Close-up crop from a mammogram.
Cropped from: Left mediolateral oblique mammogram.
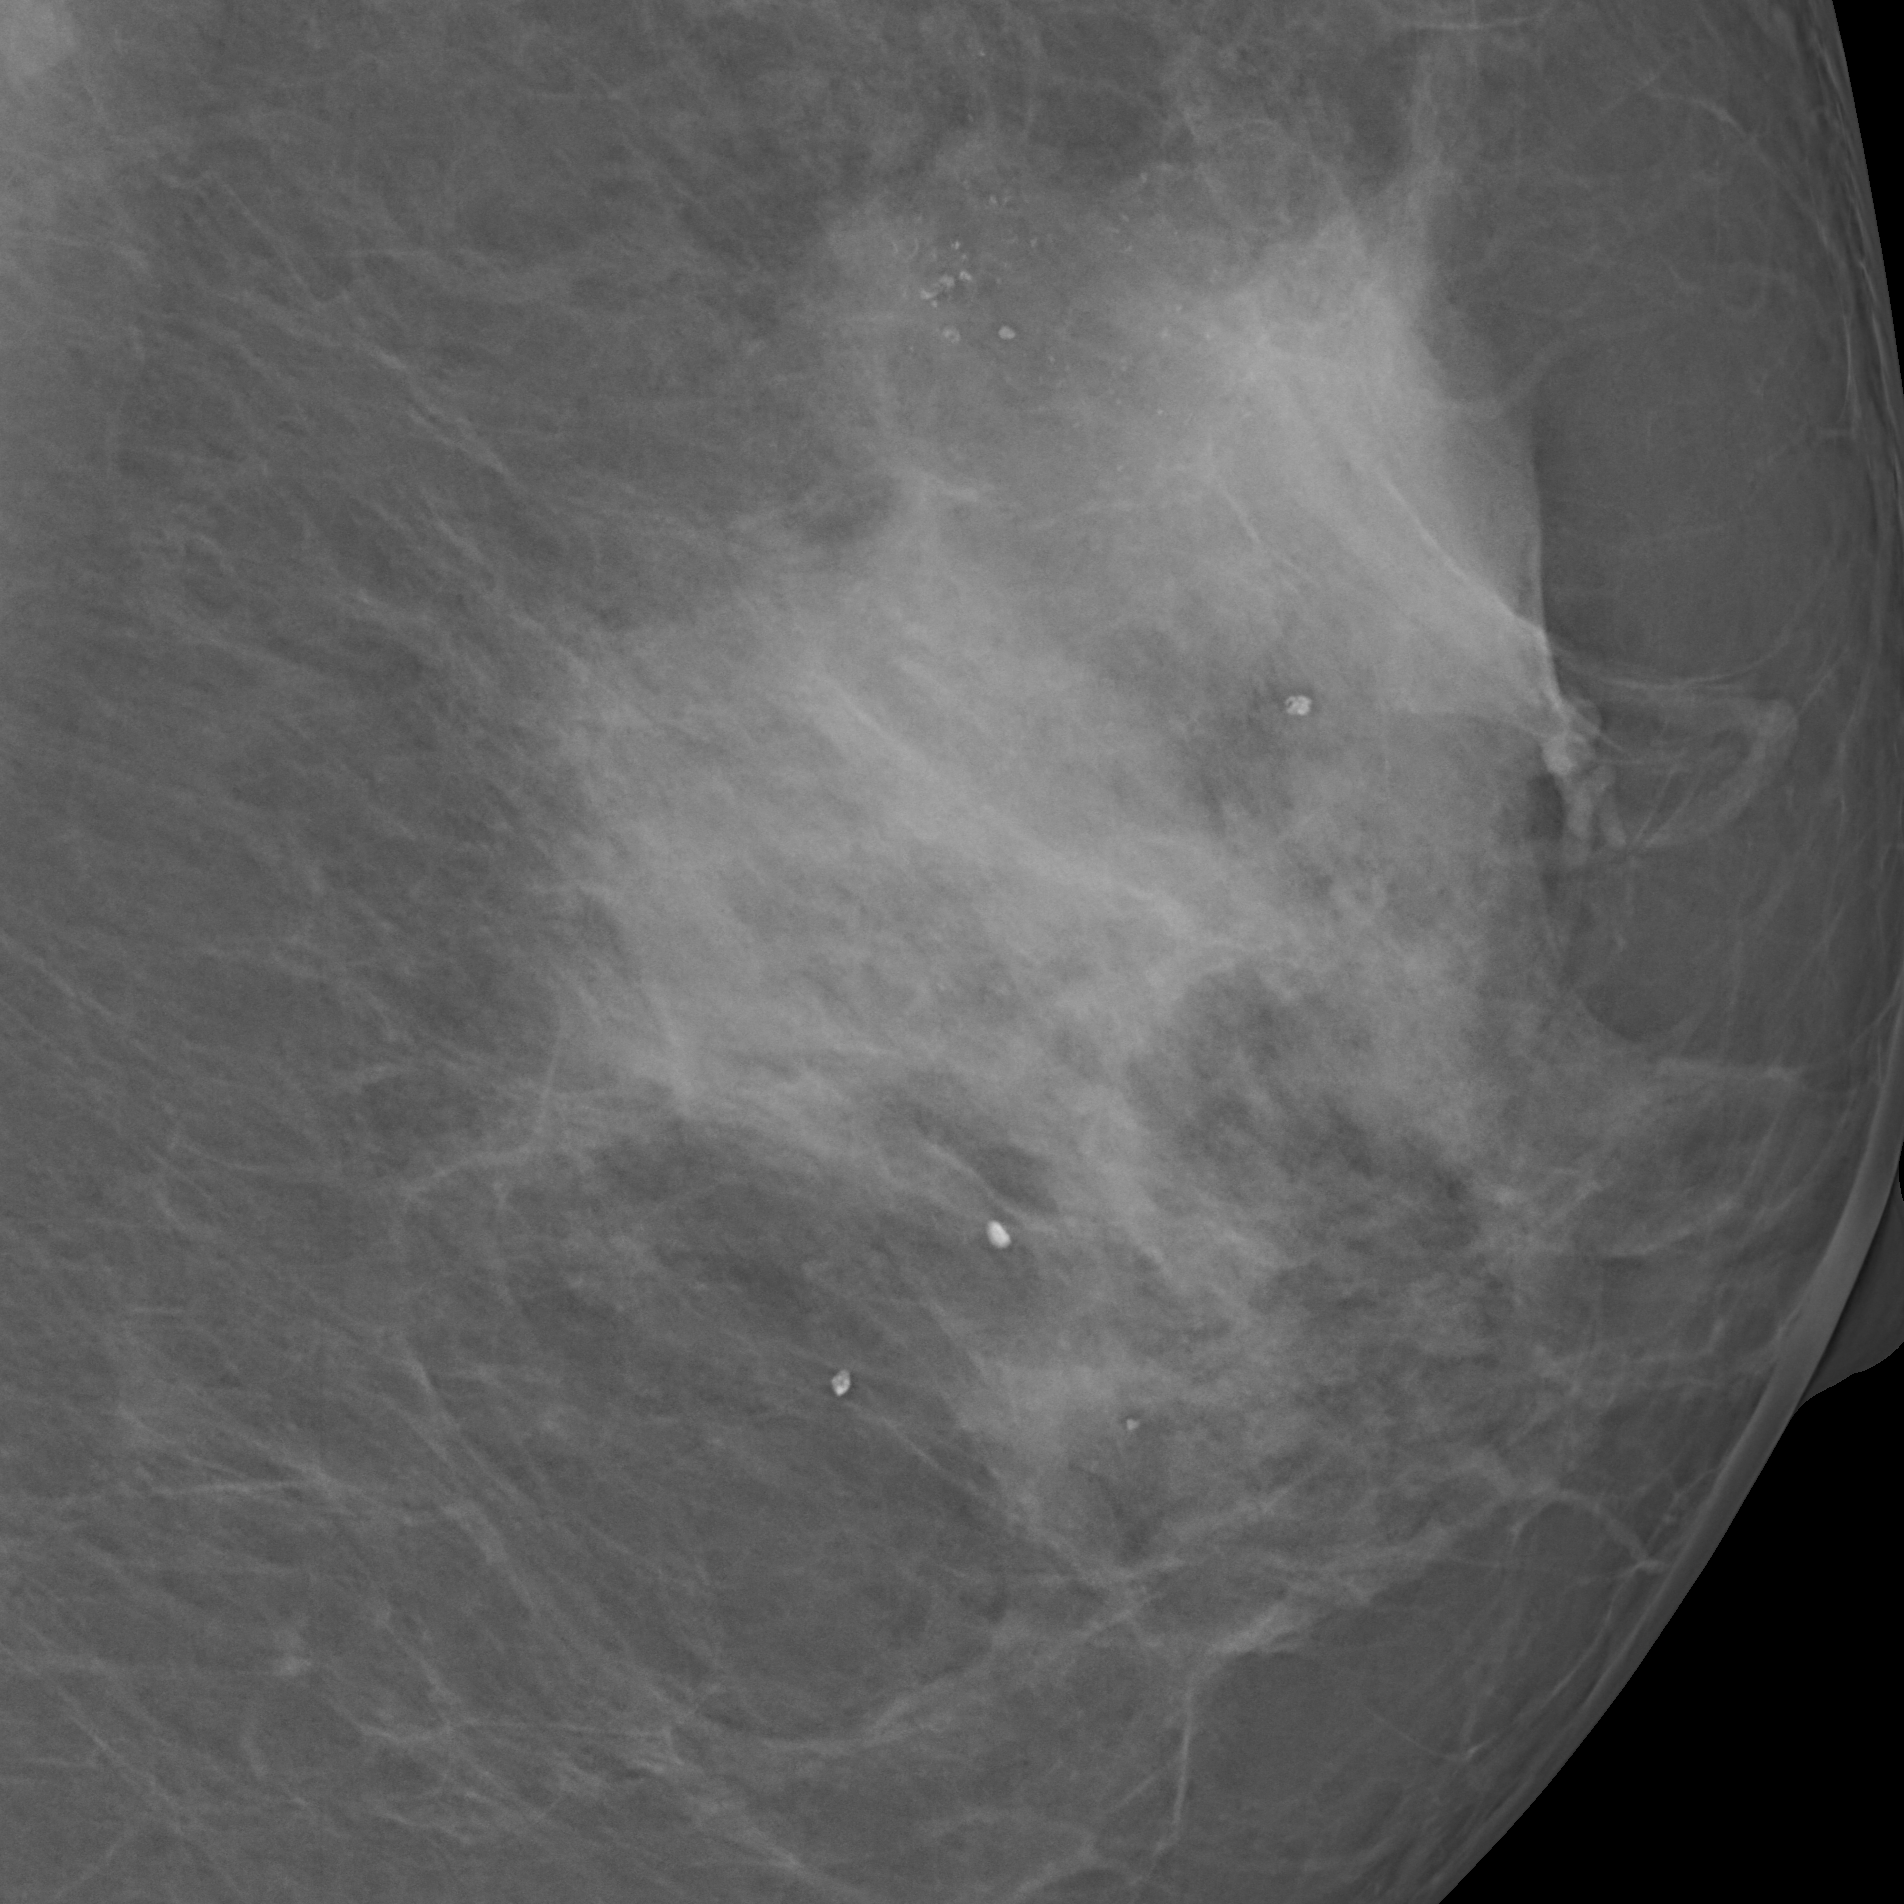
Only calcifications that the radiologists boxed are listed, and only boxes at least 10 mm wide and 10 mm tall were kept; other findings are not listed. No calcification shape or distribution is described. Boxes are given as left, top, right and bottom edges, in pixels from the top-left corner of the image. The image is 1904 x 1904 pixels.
In the image, one box marks calcifications, at {"left": 814, "top": 146, "right": 1404, "bottom": 595}.